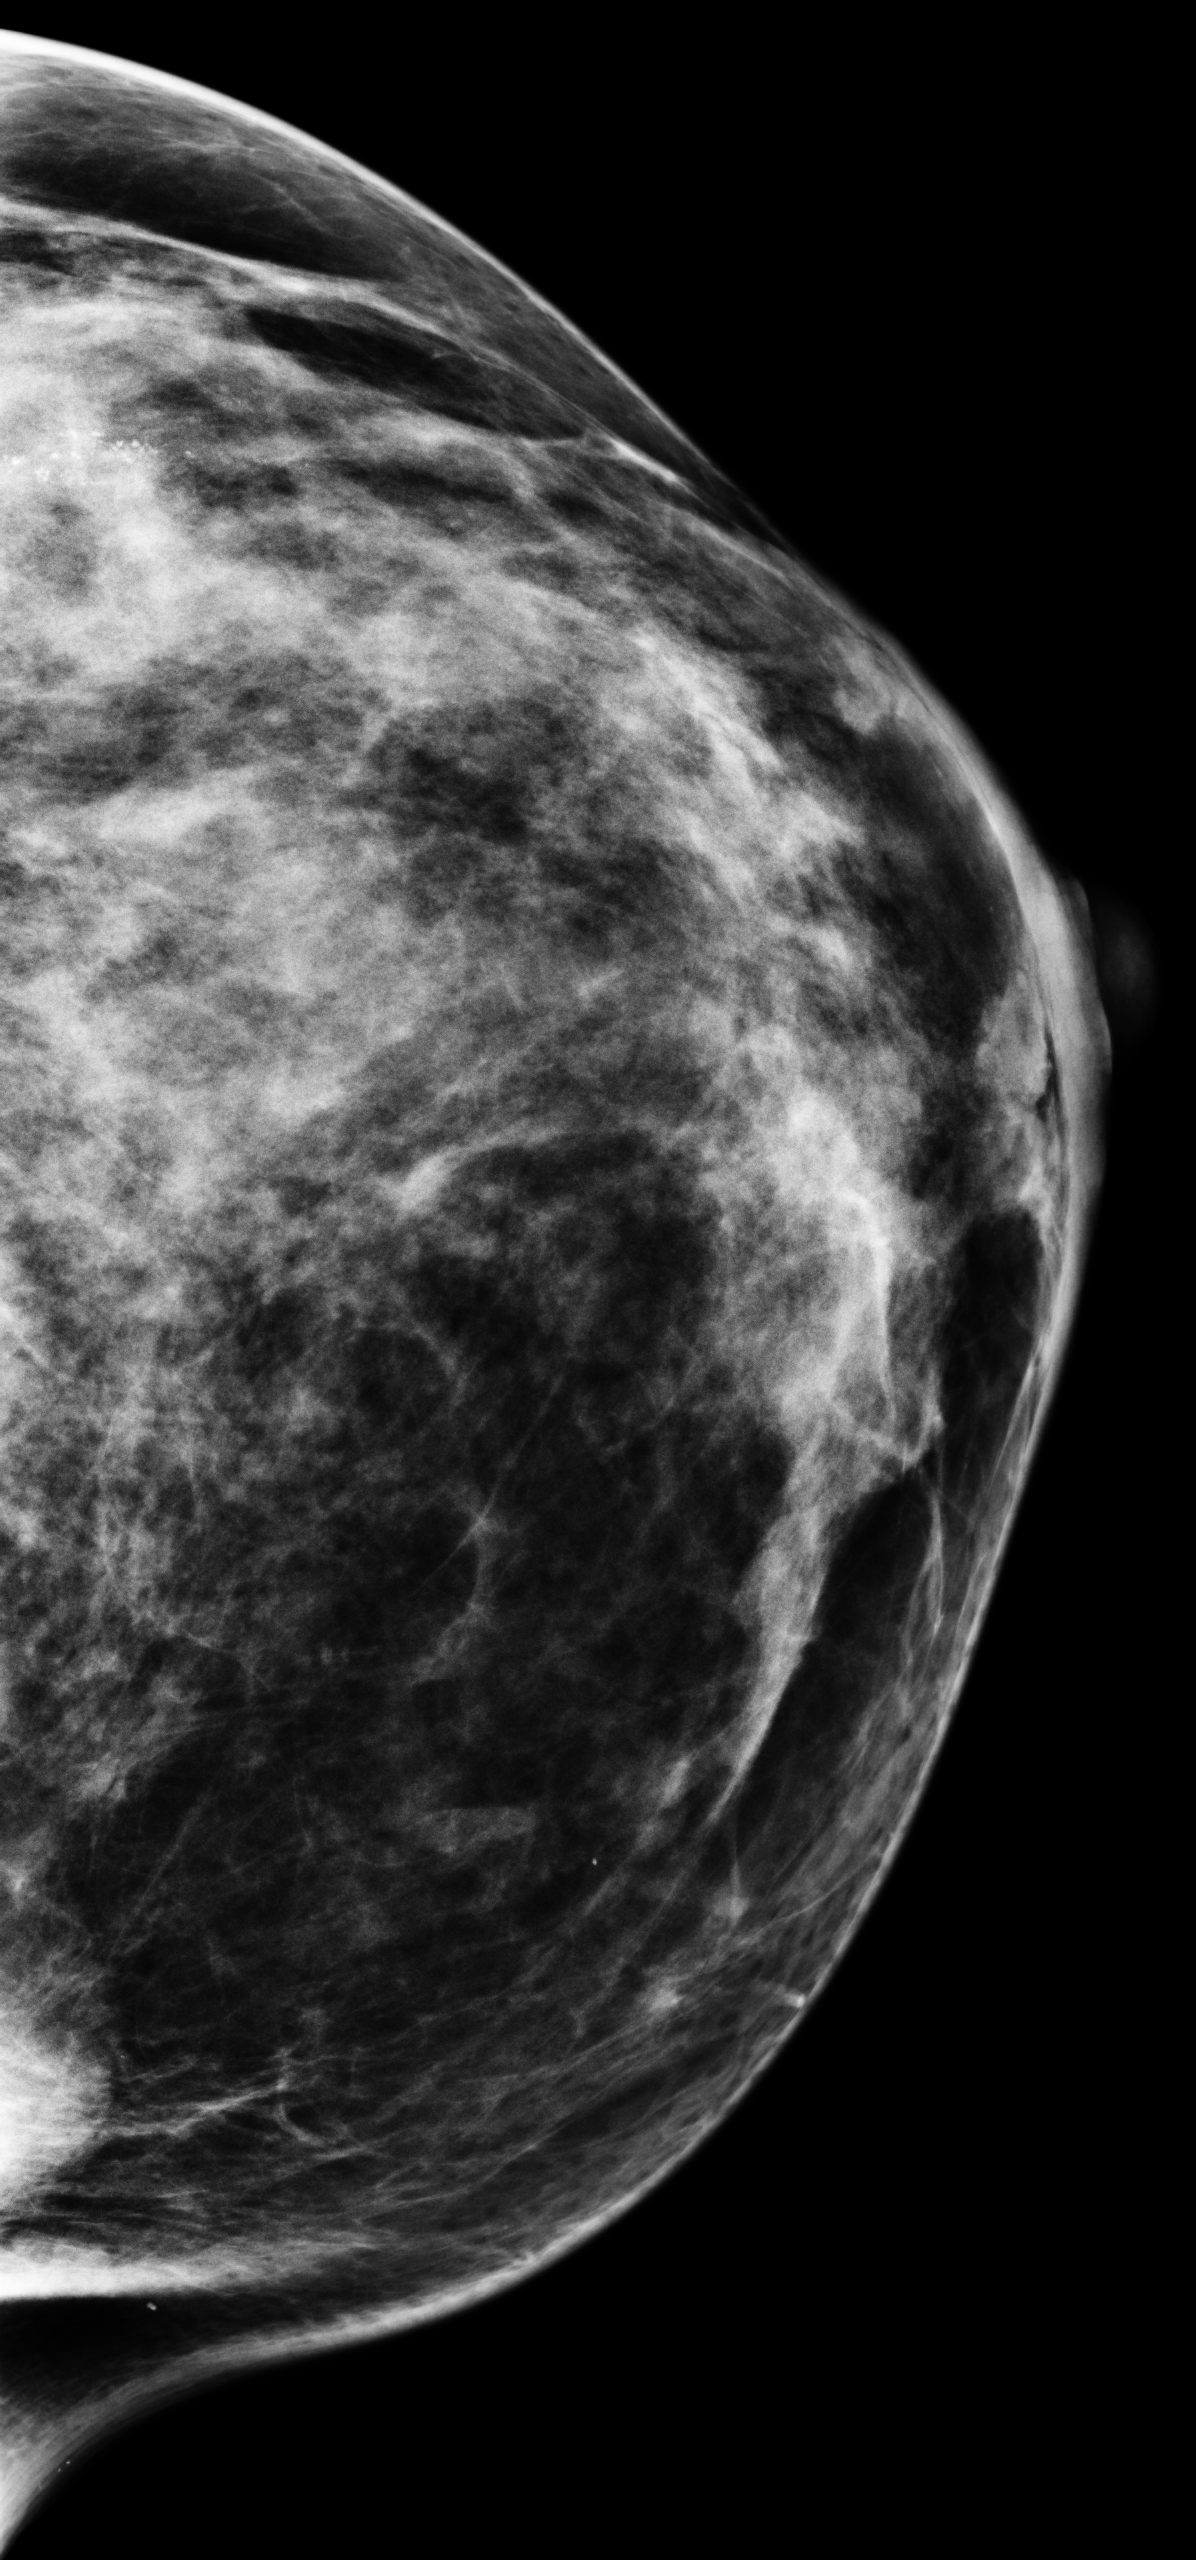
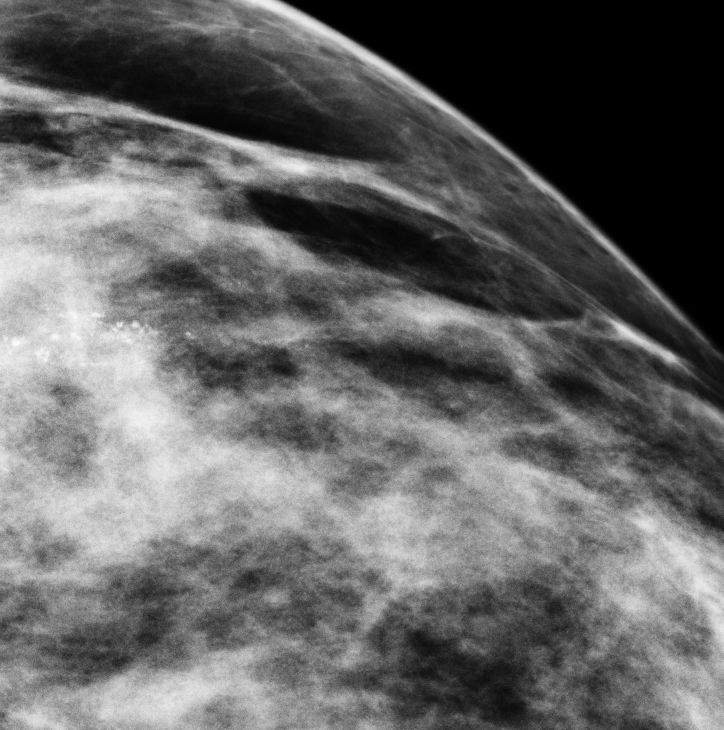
Examination: mammography. Left breast, CC view.
The image comes from a Hologic system.
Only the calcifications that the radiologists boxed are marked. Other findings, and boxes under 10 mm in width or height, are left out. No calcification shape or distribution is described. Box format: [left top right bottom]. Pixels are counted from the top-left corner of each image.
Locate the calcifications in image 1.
Marked in image 1: microcalcifications, at [0 296 230 571].
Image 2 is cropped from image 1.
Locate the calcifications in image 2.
The marked calcifications lie within [0 177 230 452] in image 2.